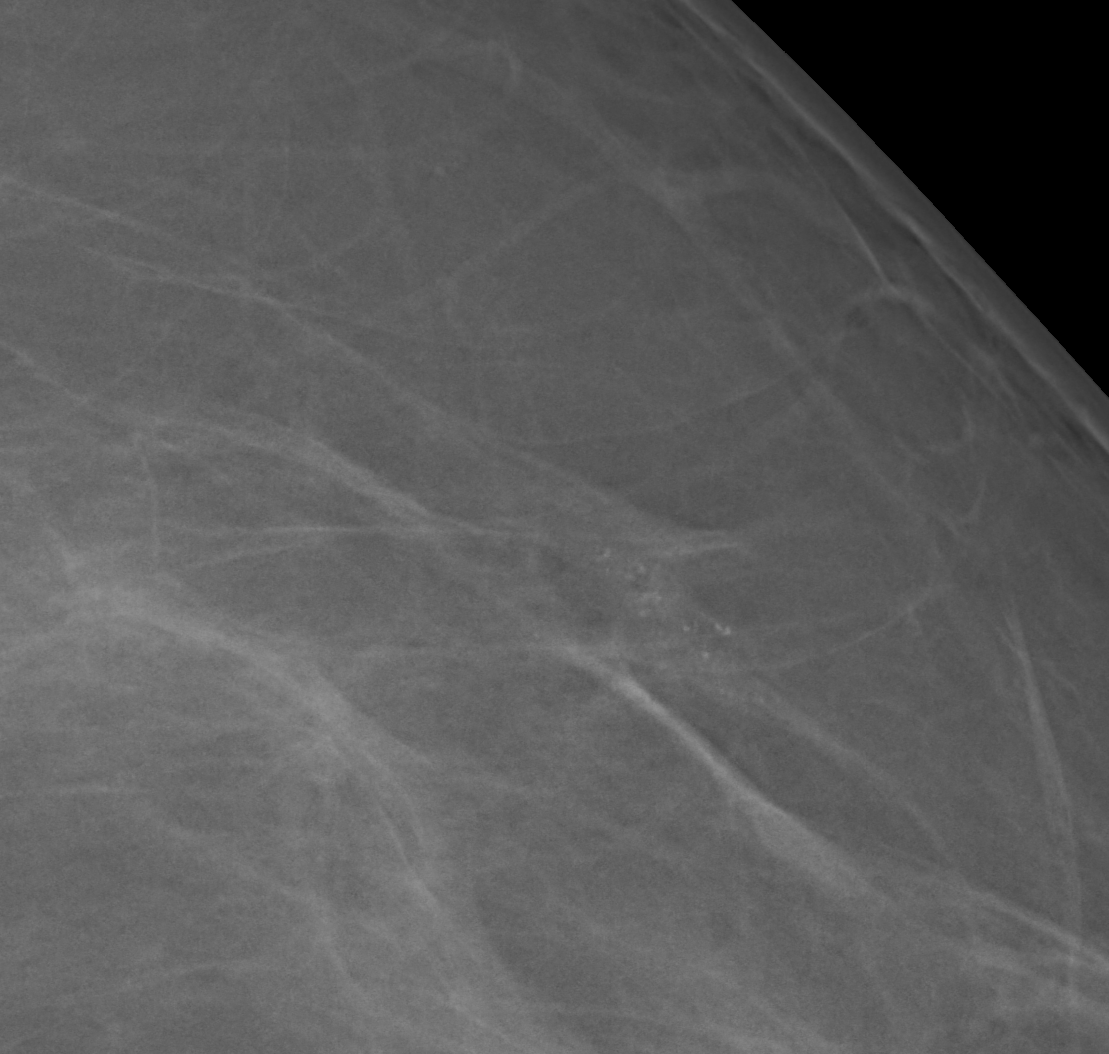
Close-up crop from a mammogram.
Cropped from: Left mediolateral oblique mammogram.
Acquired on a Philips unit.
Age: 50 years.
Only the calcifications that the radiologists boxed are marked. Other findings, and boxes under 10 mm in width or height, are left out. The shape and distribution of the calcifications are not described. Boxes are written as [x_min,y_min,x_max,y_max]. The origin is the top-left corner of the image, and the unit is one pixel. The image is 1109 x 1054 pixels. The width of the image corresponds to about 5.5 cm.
{"finding": "microcalcifications", "boxes": [[560,520,781,726]], "box_sizes": ["11 x 10 mm"]}